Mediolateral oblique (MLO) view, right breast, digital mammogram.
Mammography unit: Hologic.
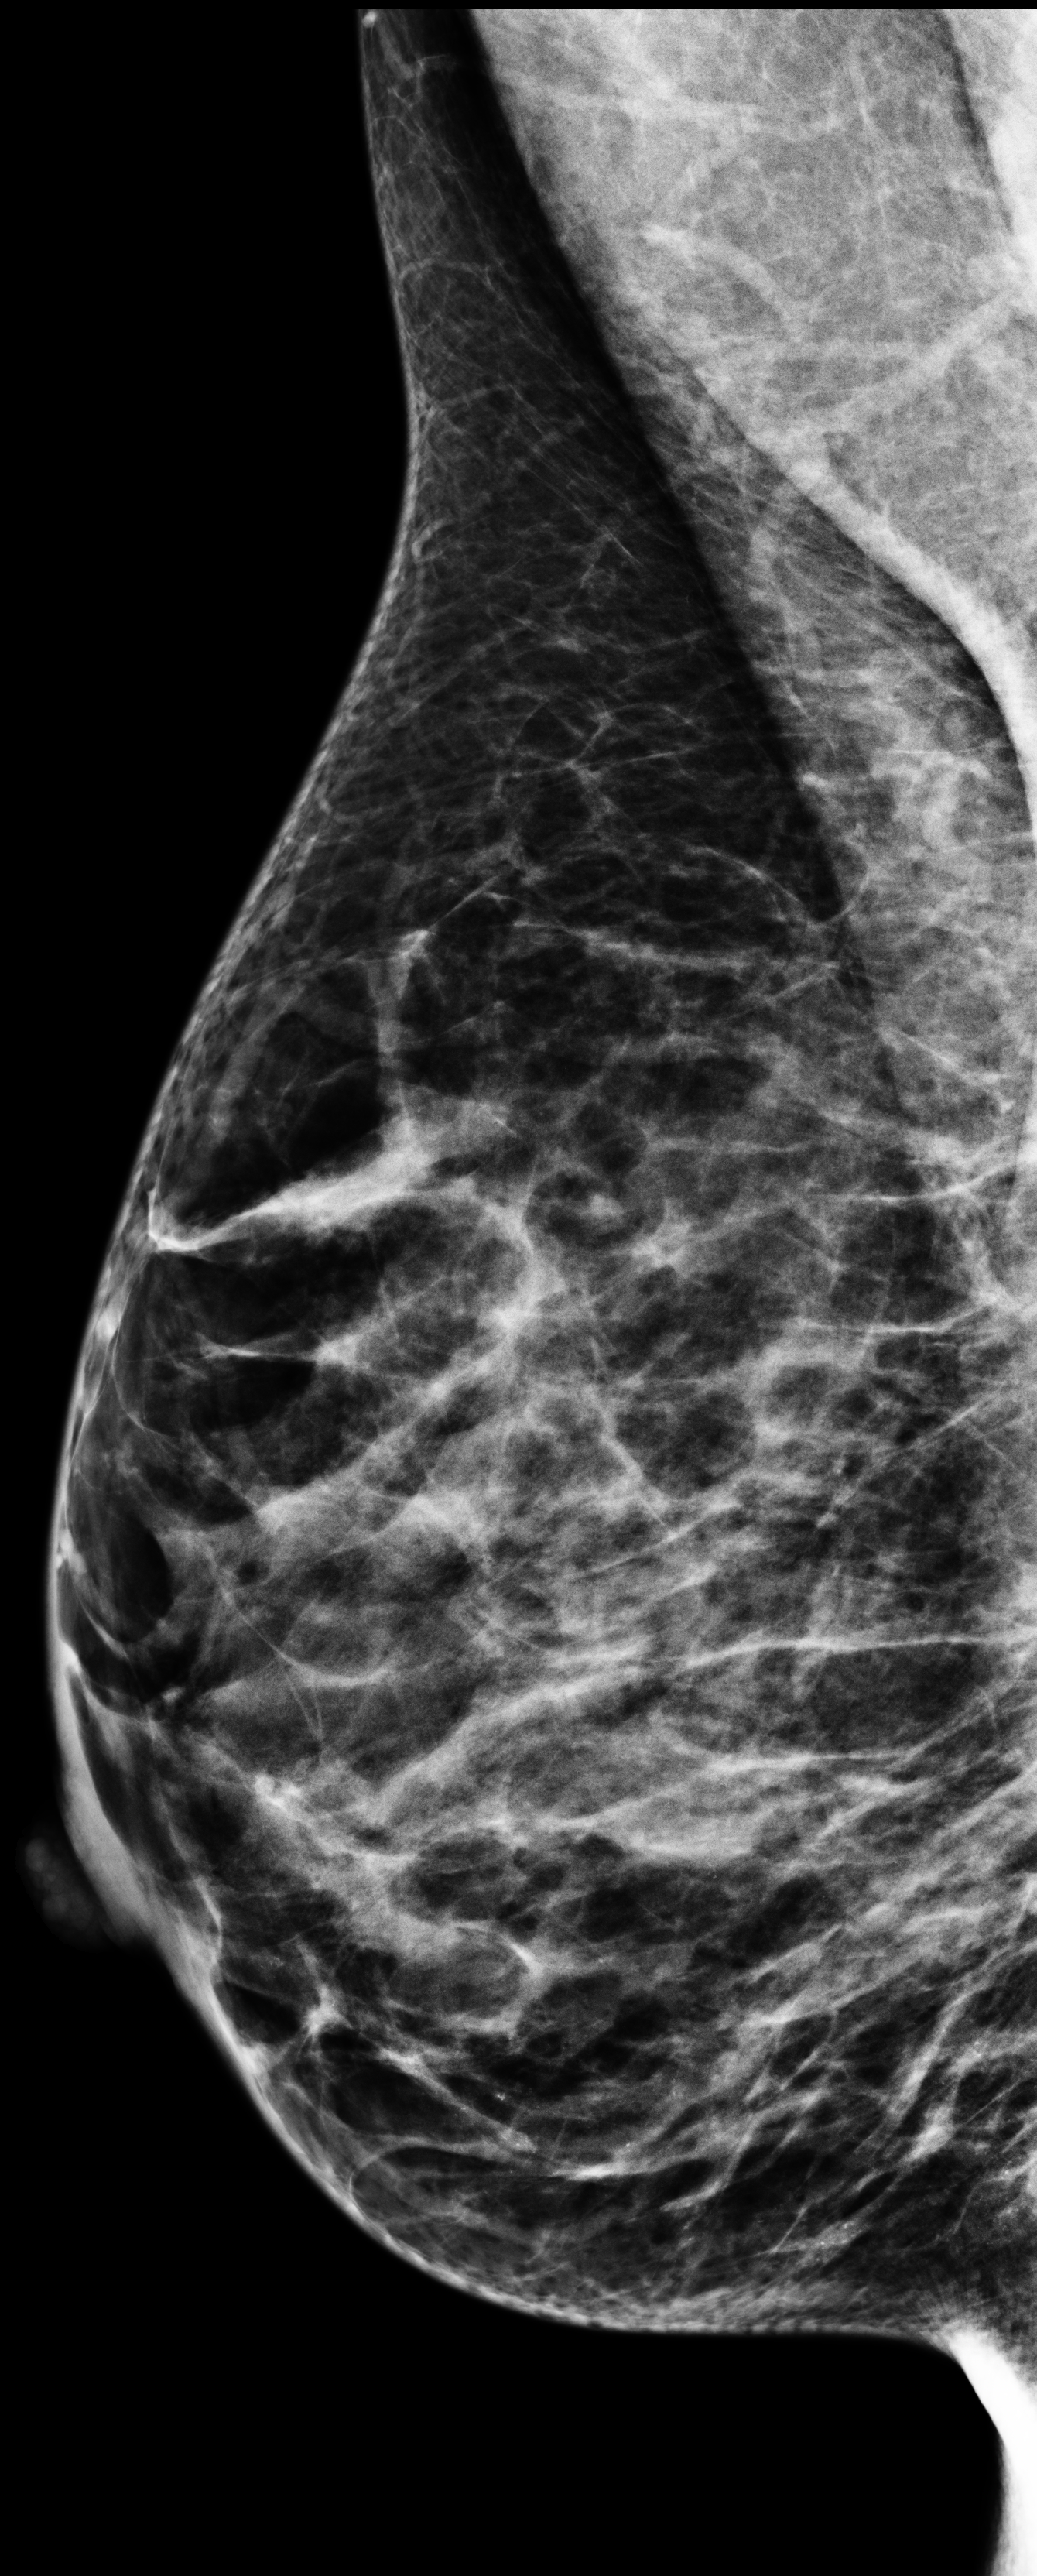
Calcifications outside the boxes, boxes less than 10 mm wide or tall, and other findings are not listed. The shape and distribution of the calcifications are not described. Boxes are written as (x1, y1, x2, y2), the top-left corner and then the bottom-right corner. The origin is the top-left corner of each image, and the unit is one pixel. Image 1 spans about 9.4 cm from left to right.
In image 1, one box marks calcifications, at (234, 1901, 1025, 2242).
Size of the box: about 72 x 31 mm (width x height).
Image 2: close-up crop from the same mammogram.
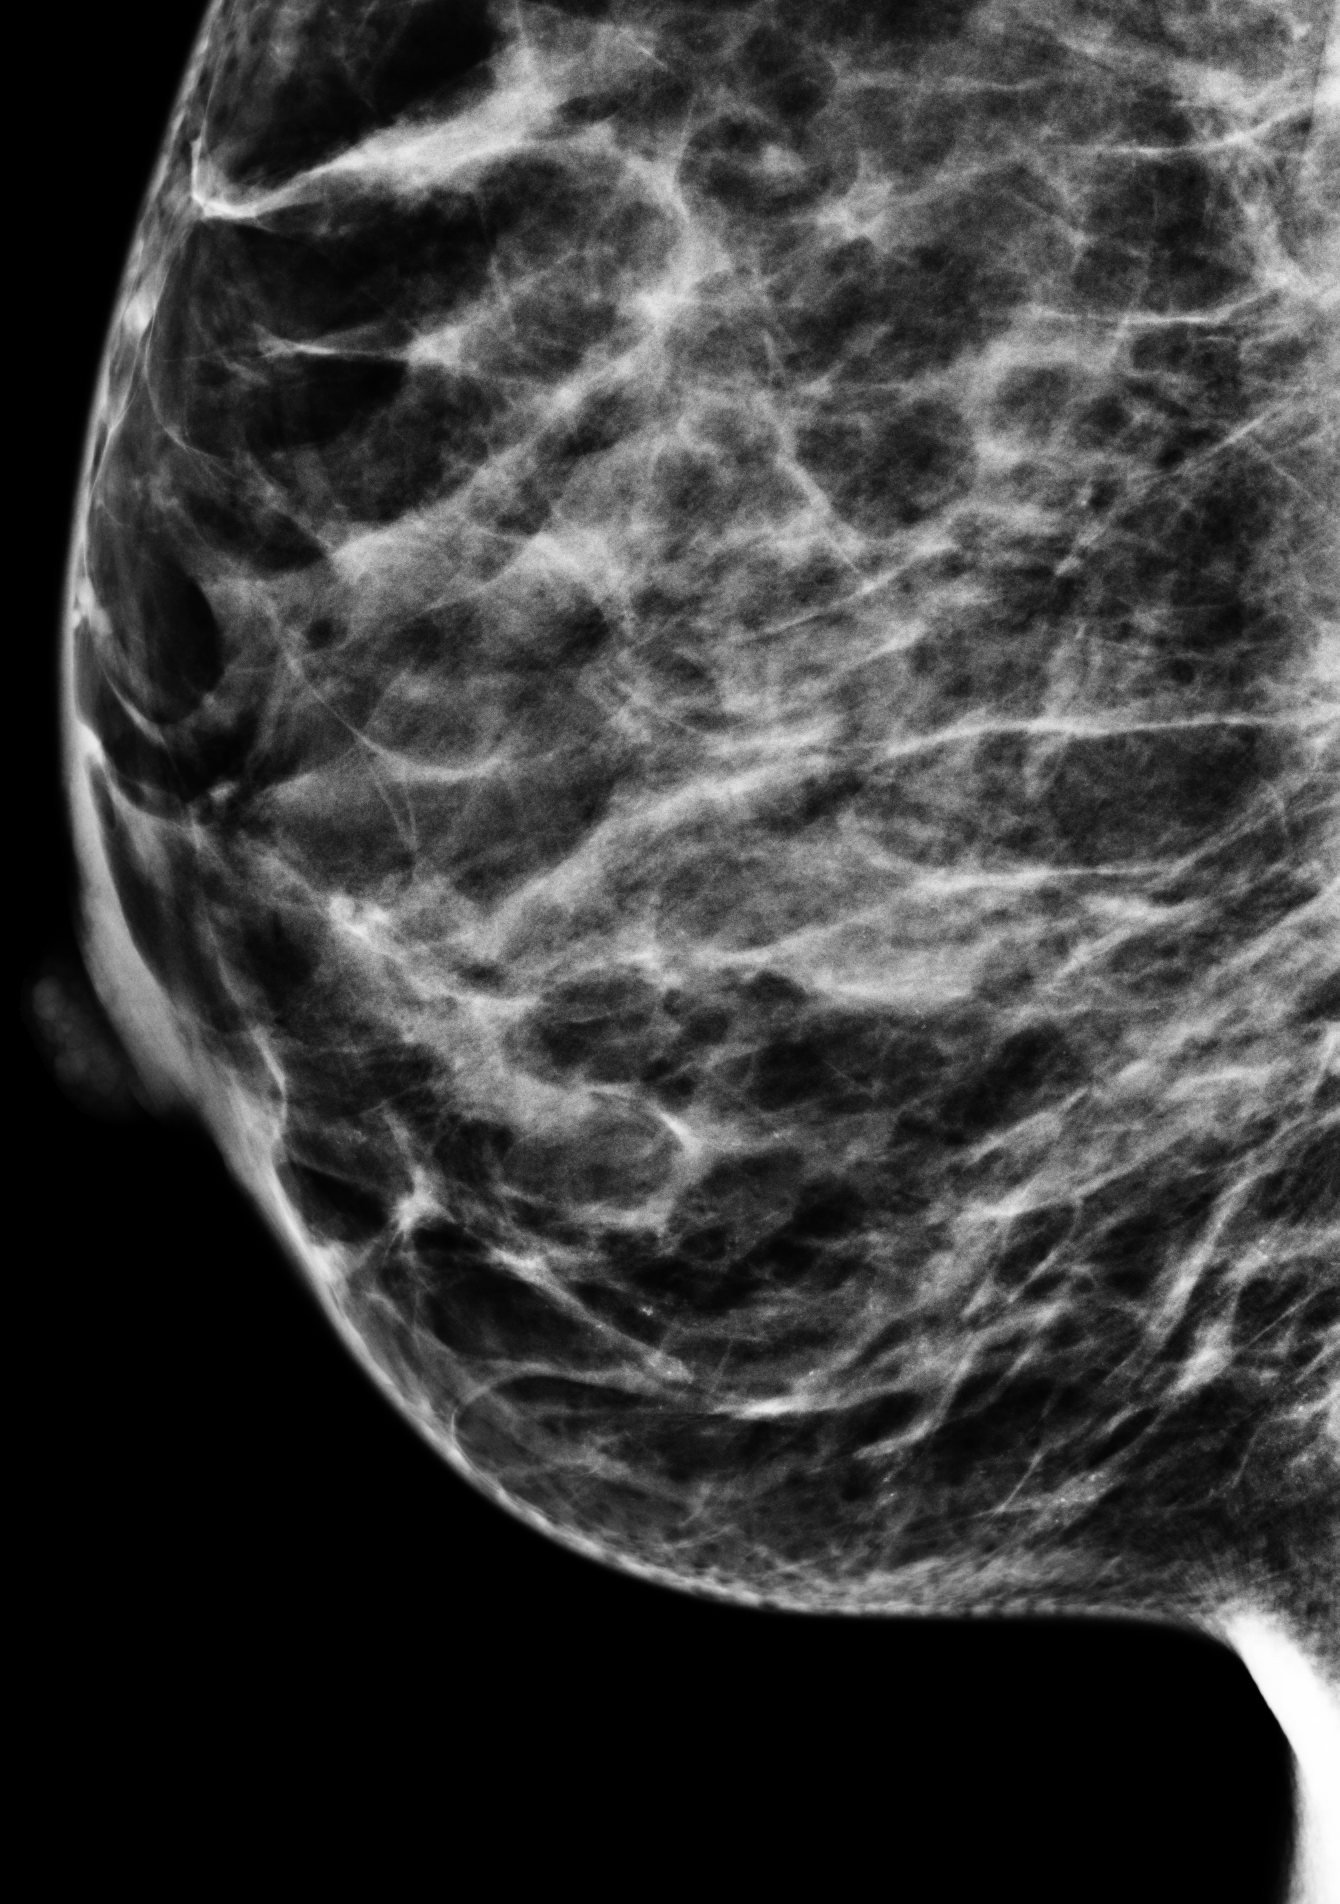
In image 2, the box around the marked calcifications lies at (303, 1058, 1325, 1498).